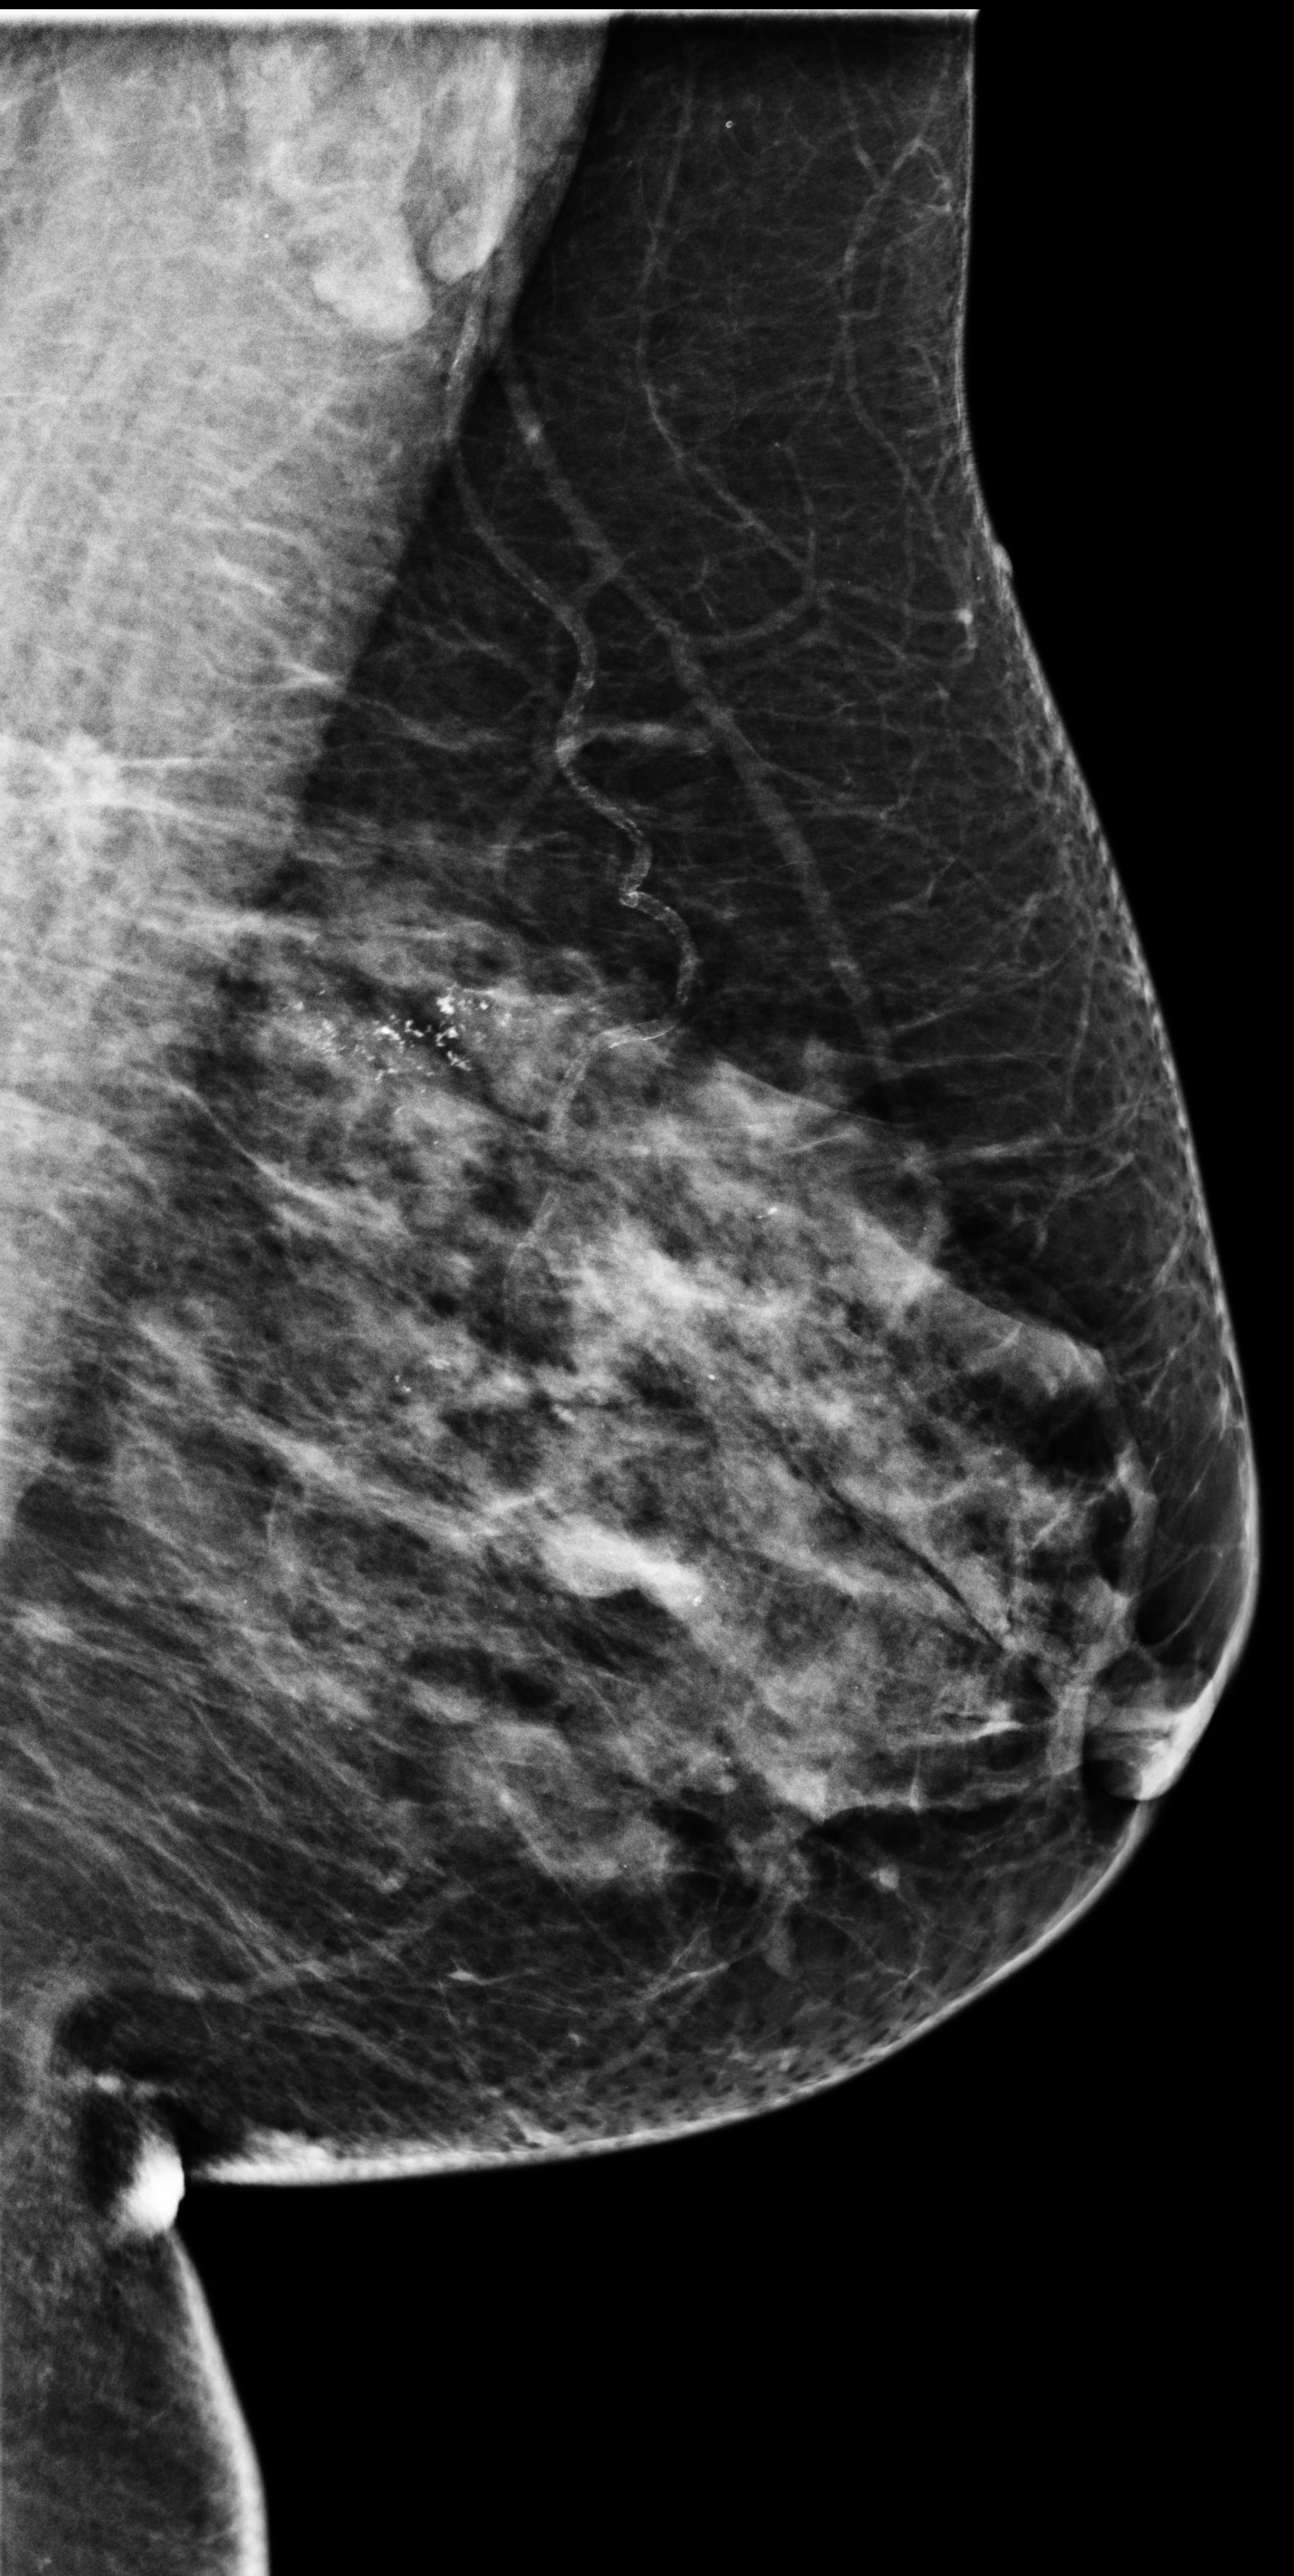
This is the MLO view of the left breast.
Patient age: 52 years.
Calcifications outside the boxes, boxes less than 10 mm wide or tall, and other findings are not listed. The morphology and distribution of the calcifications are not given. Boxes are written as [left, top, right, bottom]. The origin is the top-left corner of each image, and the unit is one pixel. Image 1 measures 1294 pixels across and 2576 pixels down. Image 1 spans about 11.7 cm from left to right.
The radiologists marked microcalcifications in image 1: [266, 948, 597, 1123].
Size of the box: about 30 x 16 mm (width x height).
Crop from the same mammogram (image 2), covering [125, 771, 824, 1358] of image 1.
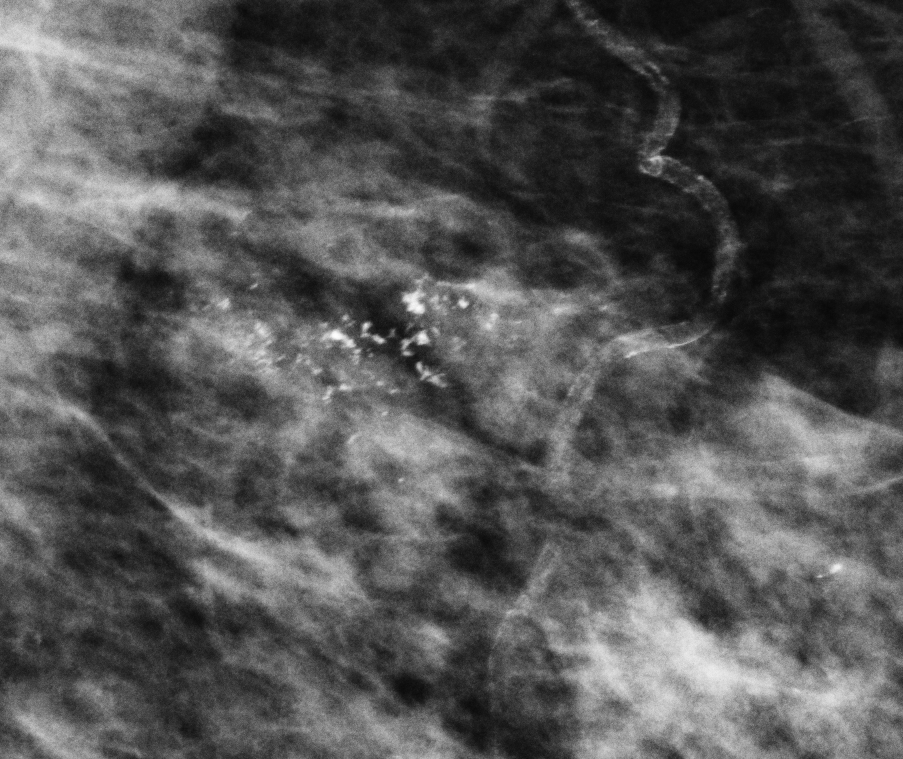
In image 2, the box around the marked calcifications lies at [182, 229, 609, 455].